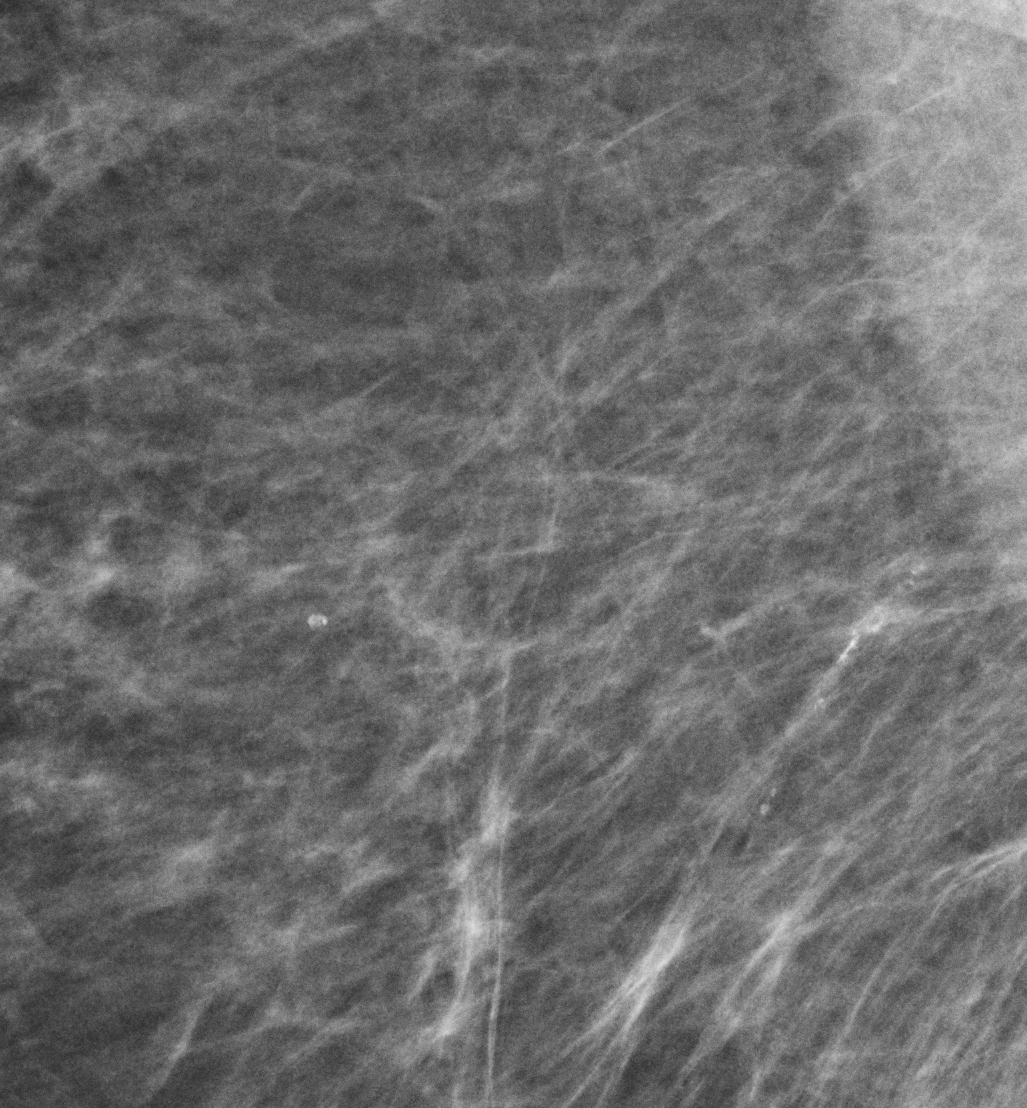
Close-up crop from a mammogram.
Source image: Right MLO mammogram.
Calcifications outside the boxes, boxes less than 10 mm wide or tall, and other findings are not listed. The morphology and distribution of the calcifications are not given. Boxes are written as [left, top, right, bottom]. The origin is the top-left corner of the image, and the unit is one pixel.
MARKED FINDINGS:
Calcifications are marked (one box): [732, 543, 957, 853].